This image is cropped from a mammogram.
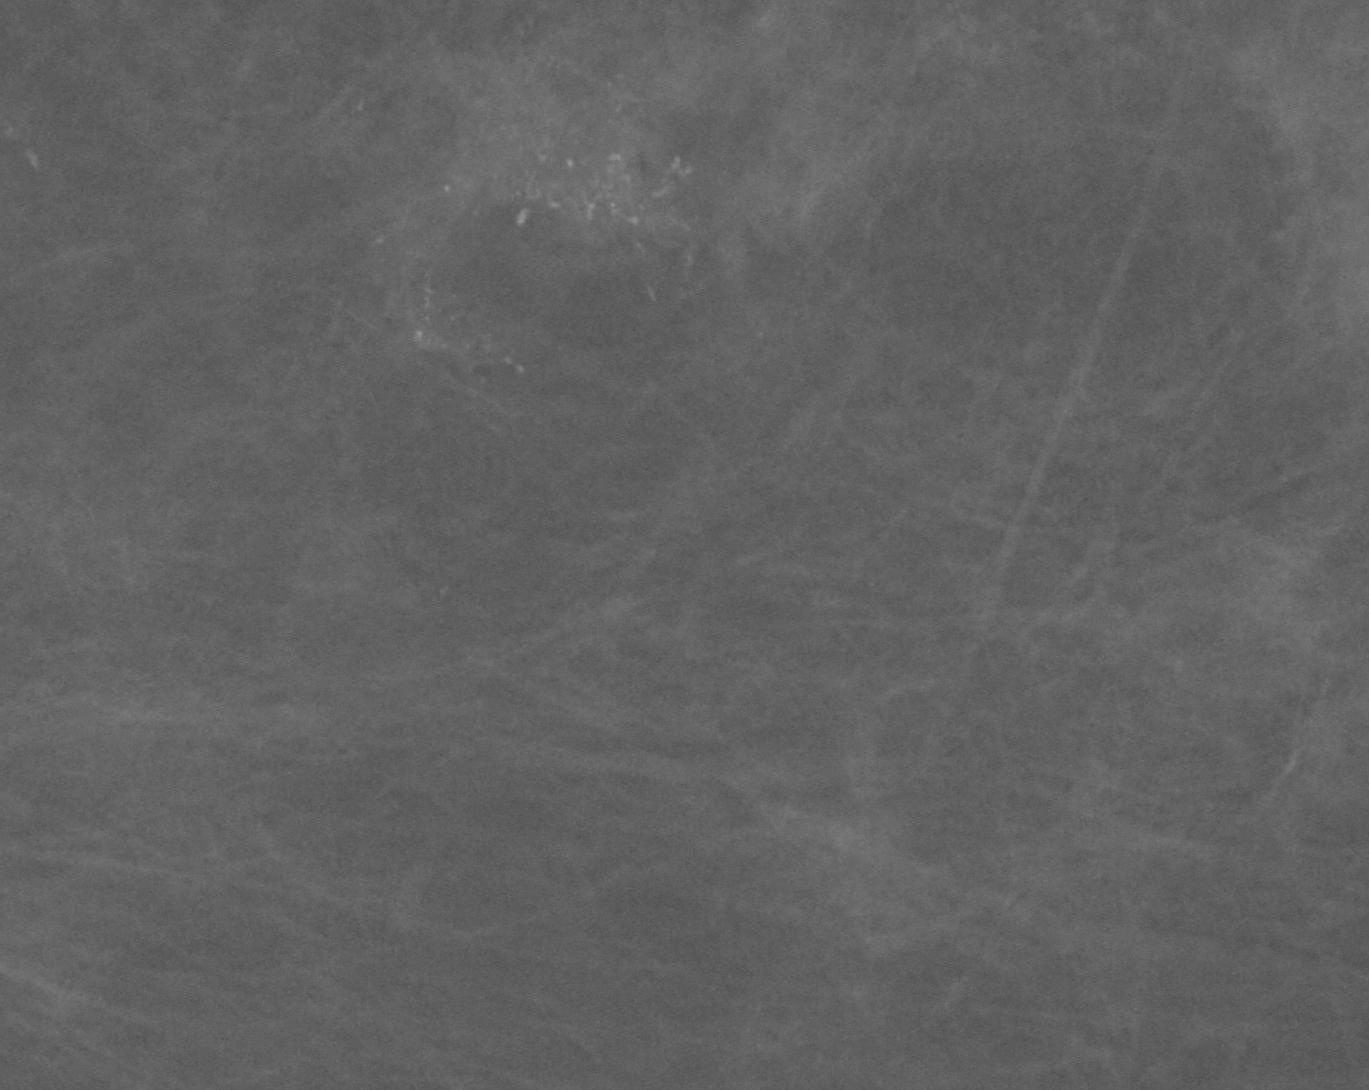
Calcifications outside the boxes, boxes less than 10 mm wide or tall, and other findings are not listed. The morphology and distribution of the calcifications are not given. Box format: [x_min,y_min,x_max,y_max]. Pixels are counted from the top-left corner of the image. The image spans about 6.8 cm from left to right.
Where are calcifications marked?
Marked: calcifications, at [341,58,735,383].
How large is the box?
Size of the box: about 20 x 16 mm (width x height).